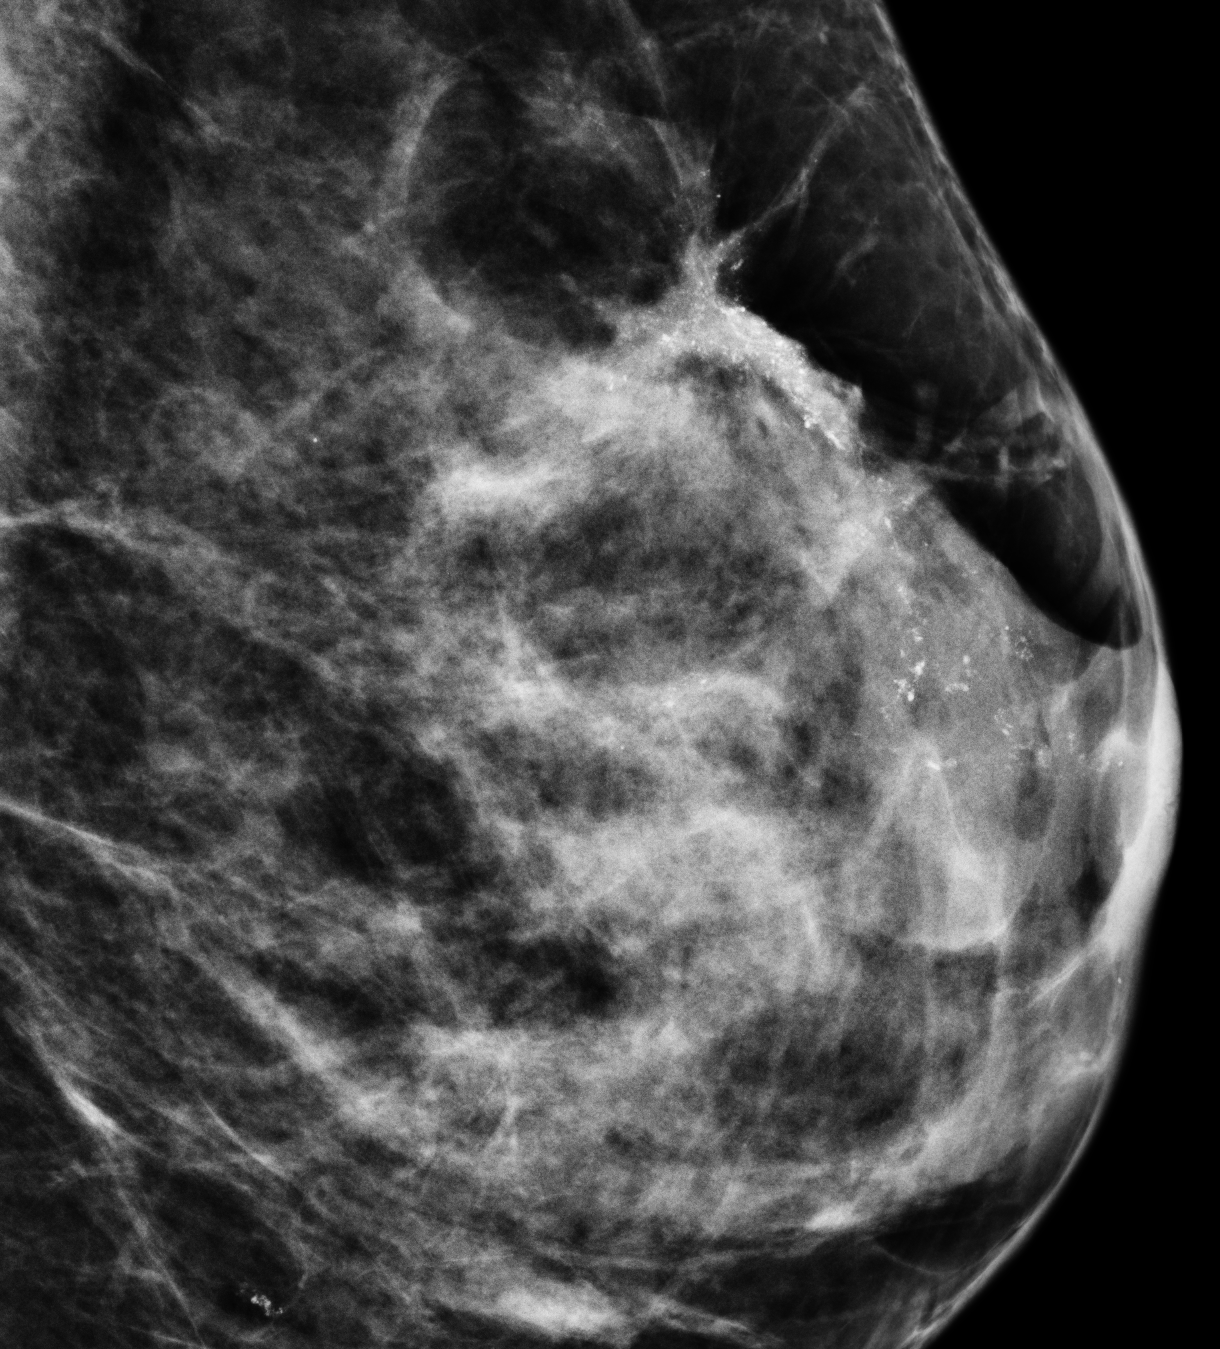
Close-up crop from a mammogram.
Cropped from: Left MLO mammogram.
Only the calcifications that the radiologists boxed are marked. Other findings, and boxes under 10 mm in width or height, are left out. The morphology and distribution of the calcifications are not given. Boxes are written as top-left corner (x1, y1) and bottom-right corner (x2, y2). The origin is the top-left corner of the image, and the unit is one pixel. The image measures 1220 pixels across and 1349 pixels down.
Marked calcifications: {"x1": 561, "y1": 224, "x2": 887, "y2": 453}; {"x1": 885, "y1": 549, "x2": 1098, "y2": 803}